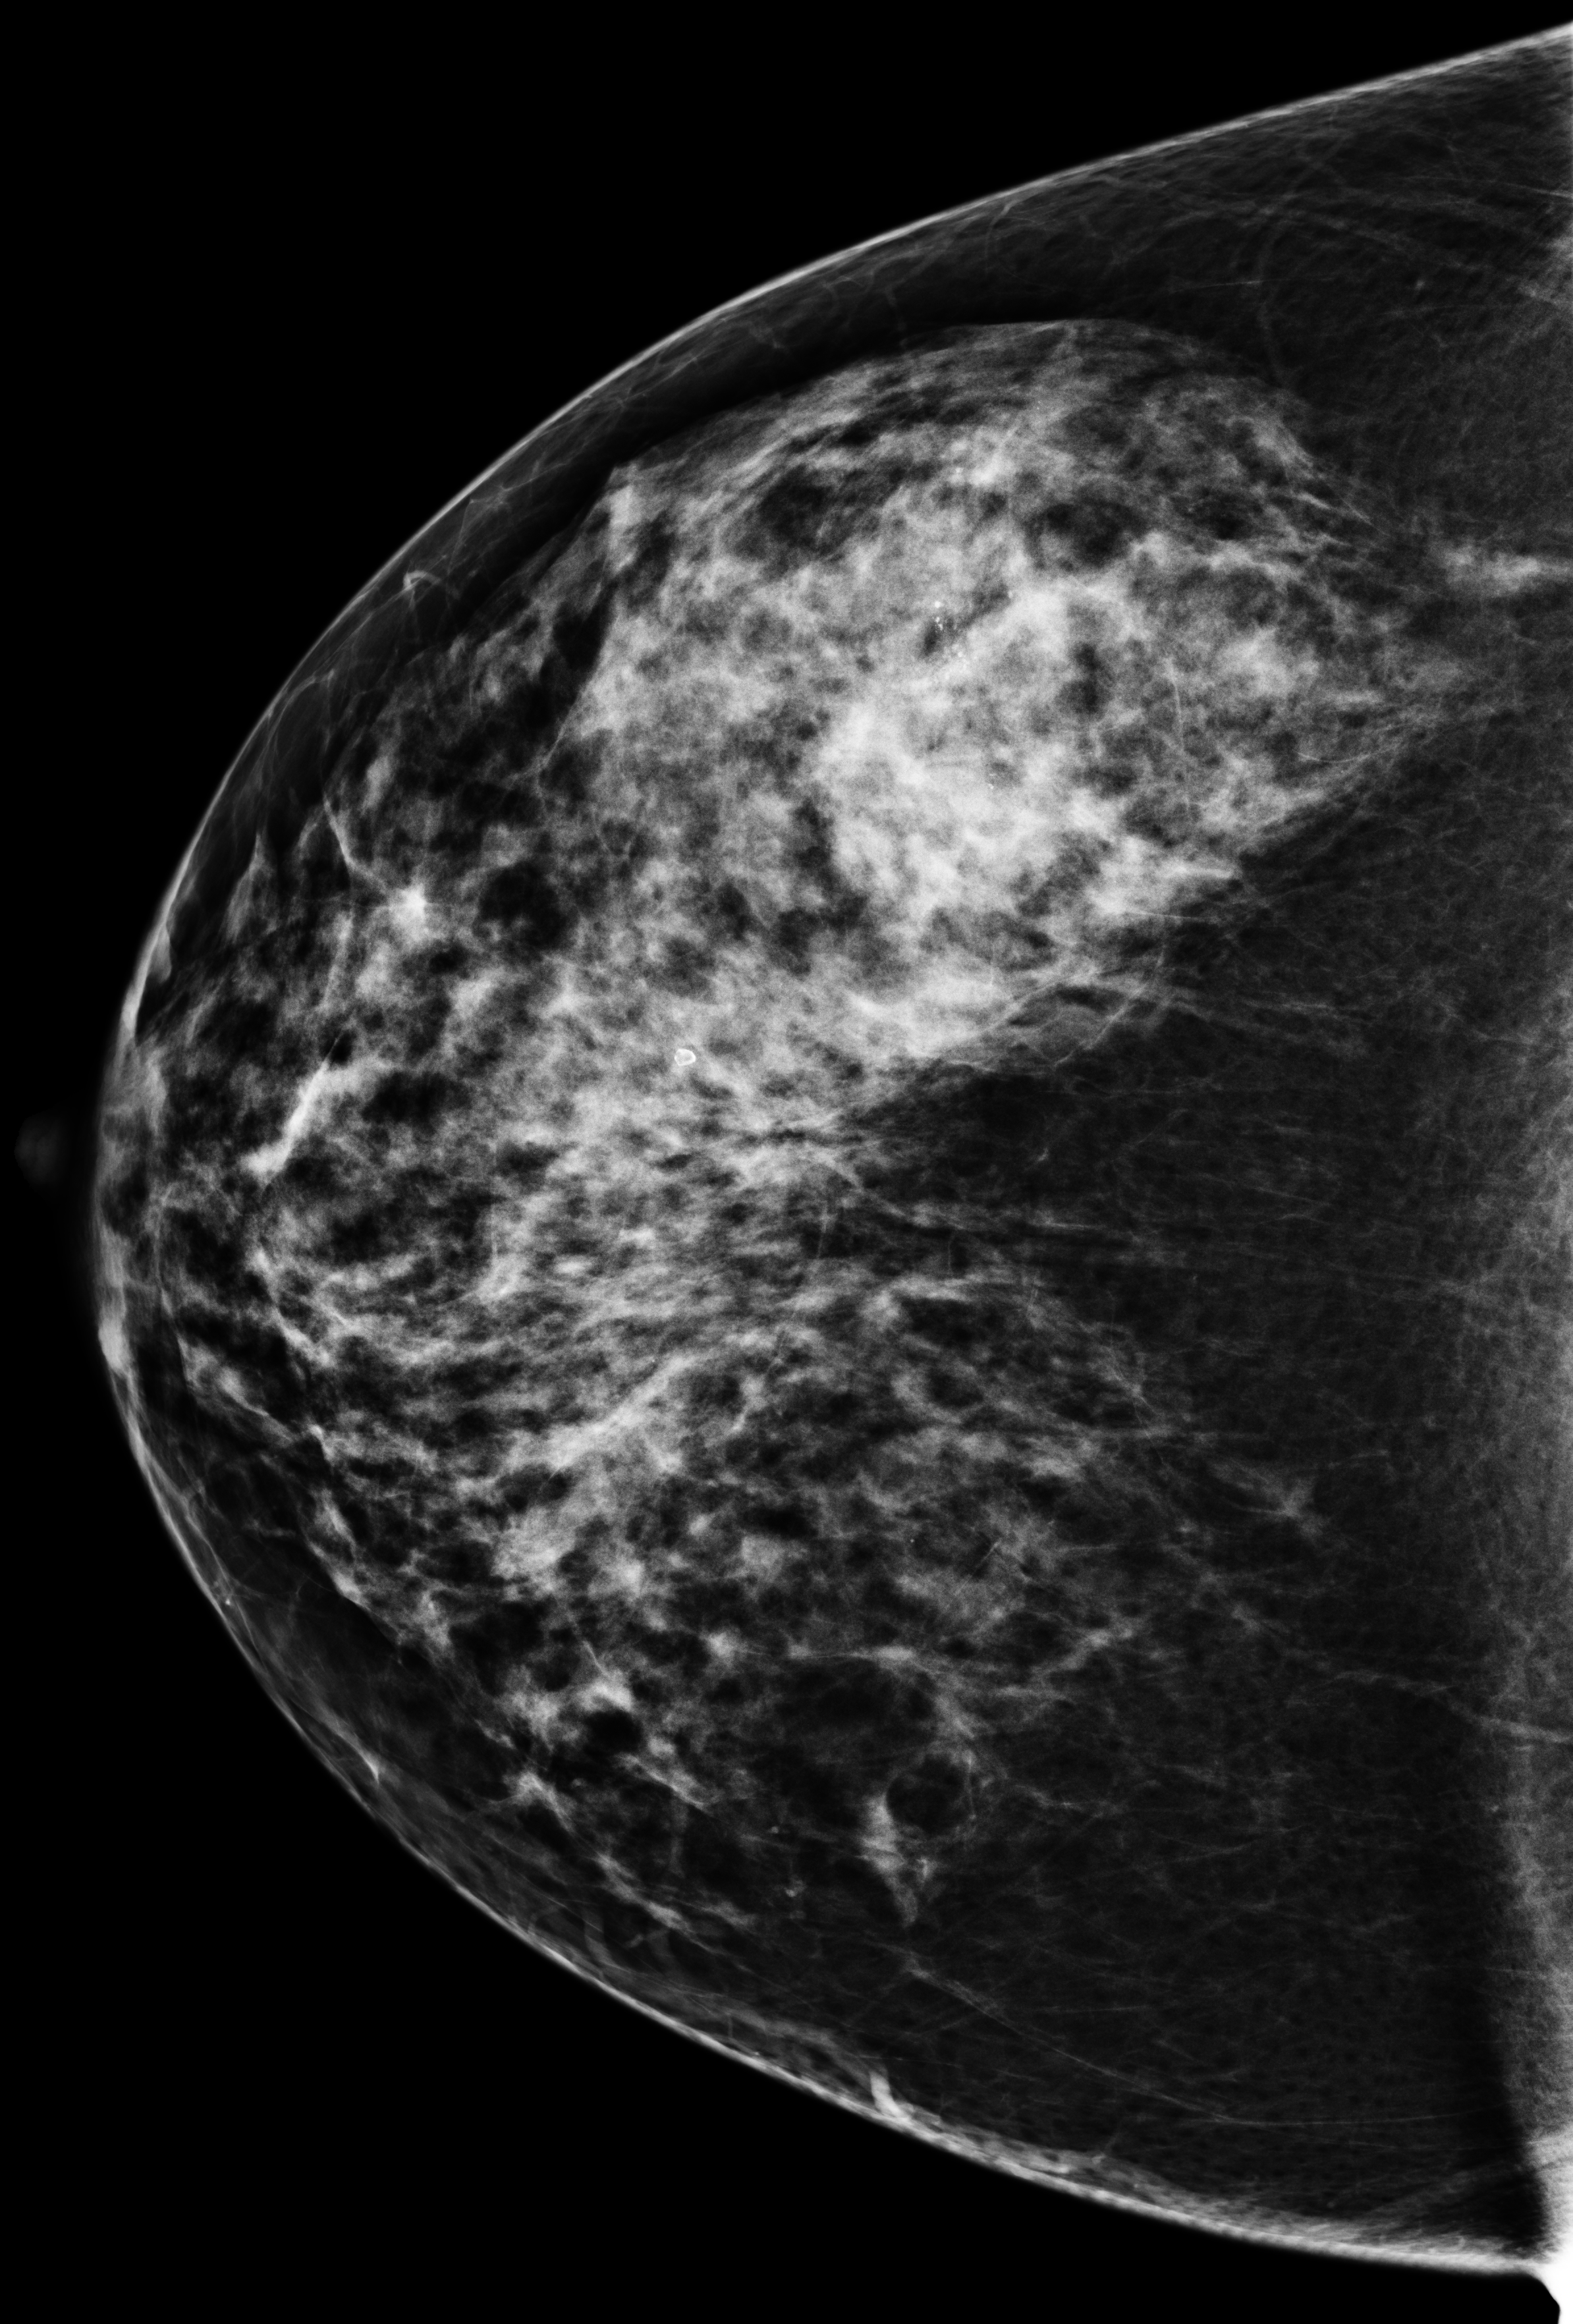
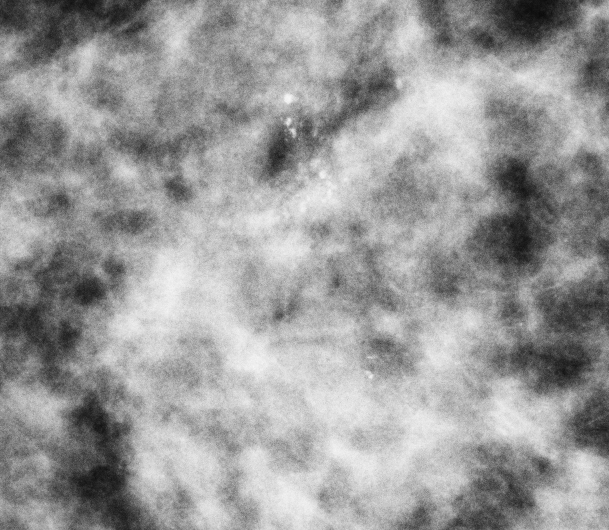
Examination: mammography. Right breast, craniocaudal (CC) view.
The image comes from a Hologic system.
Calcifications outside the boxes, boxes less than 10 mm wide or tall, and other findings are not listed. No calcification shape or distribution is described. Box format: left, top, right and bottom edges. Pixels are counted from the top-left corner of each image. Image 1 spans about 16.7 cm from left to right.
In image 1, one box marks microcalcifications, at (left=904, top=592, right=1001, bottom=691).
Size of the box: about 10 x 11 mm (width x height).
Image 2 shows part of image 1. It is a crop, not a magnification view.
Within this crop (image 2) the box around the marked calcifications lies at (left=238, top=79, right=385, bottom=230).